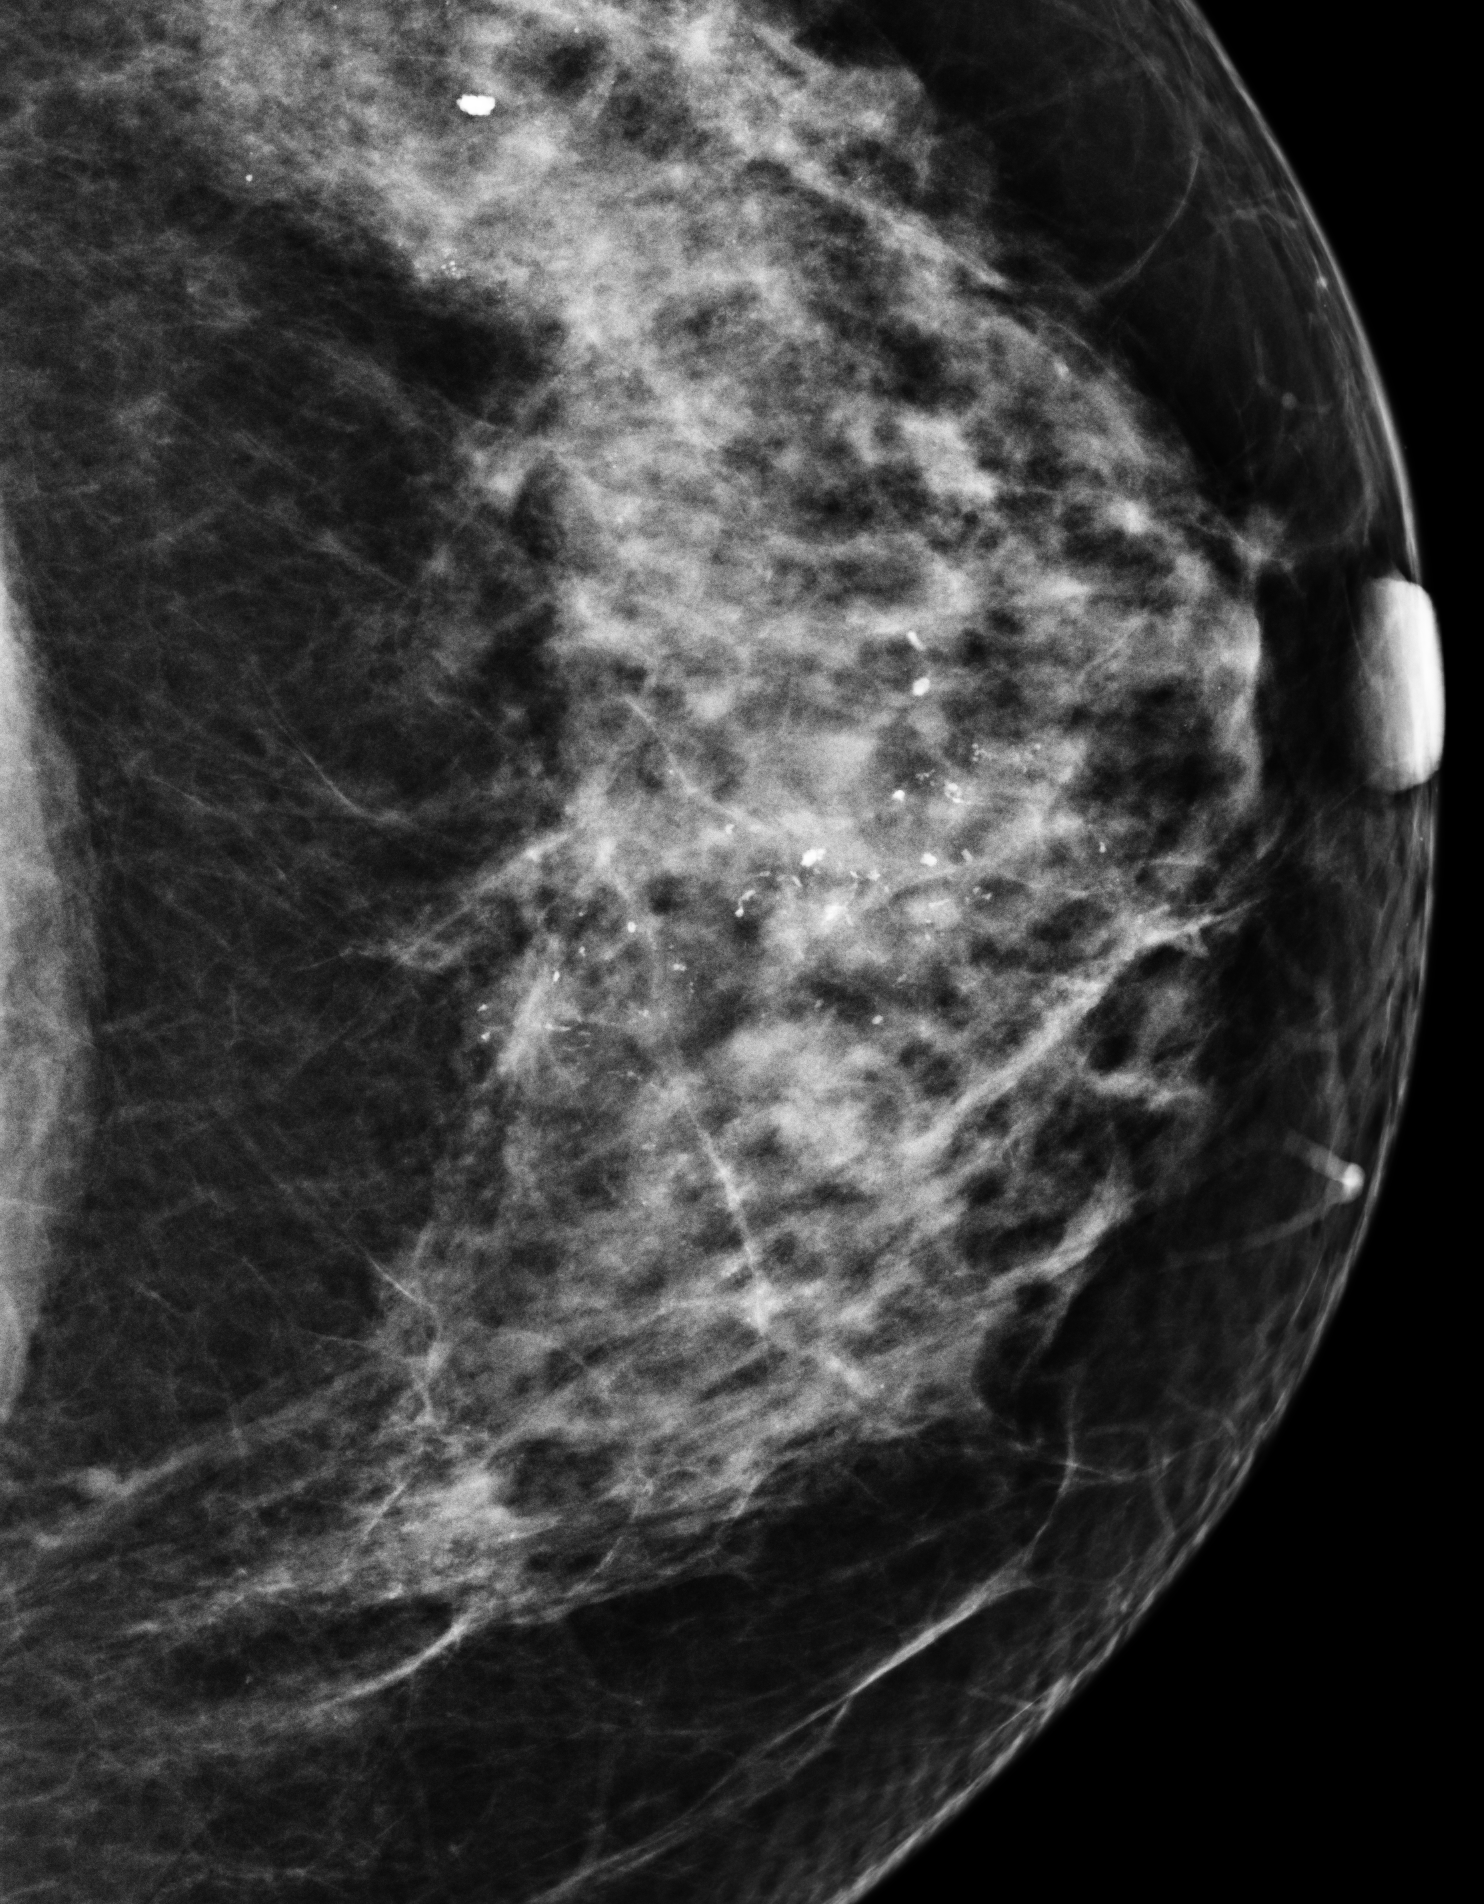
Cropped detail of a digital mammogram.
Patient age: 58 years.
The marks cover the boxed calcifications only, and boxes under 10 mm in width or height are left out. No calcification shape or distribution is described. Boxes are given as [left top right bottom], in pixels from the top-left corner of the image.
Marked: microcalcifications, at [397 499 1211 1313].